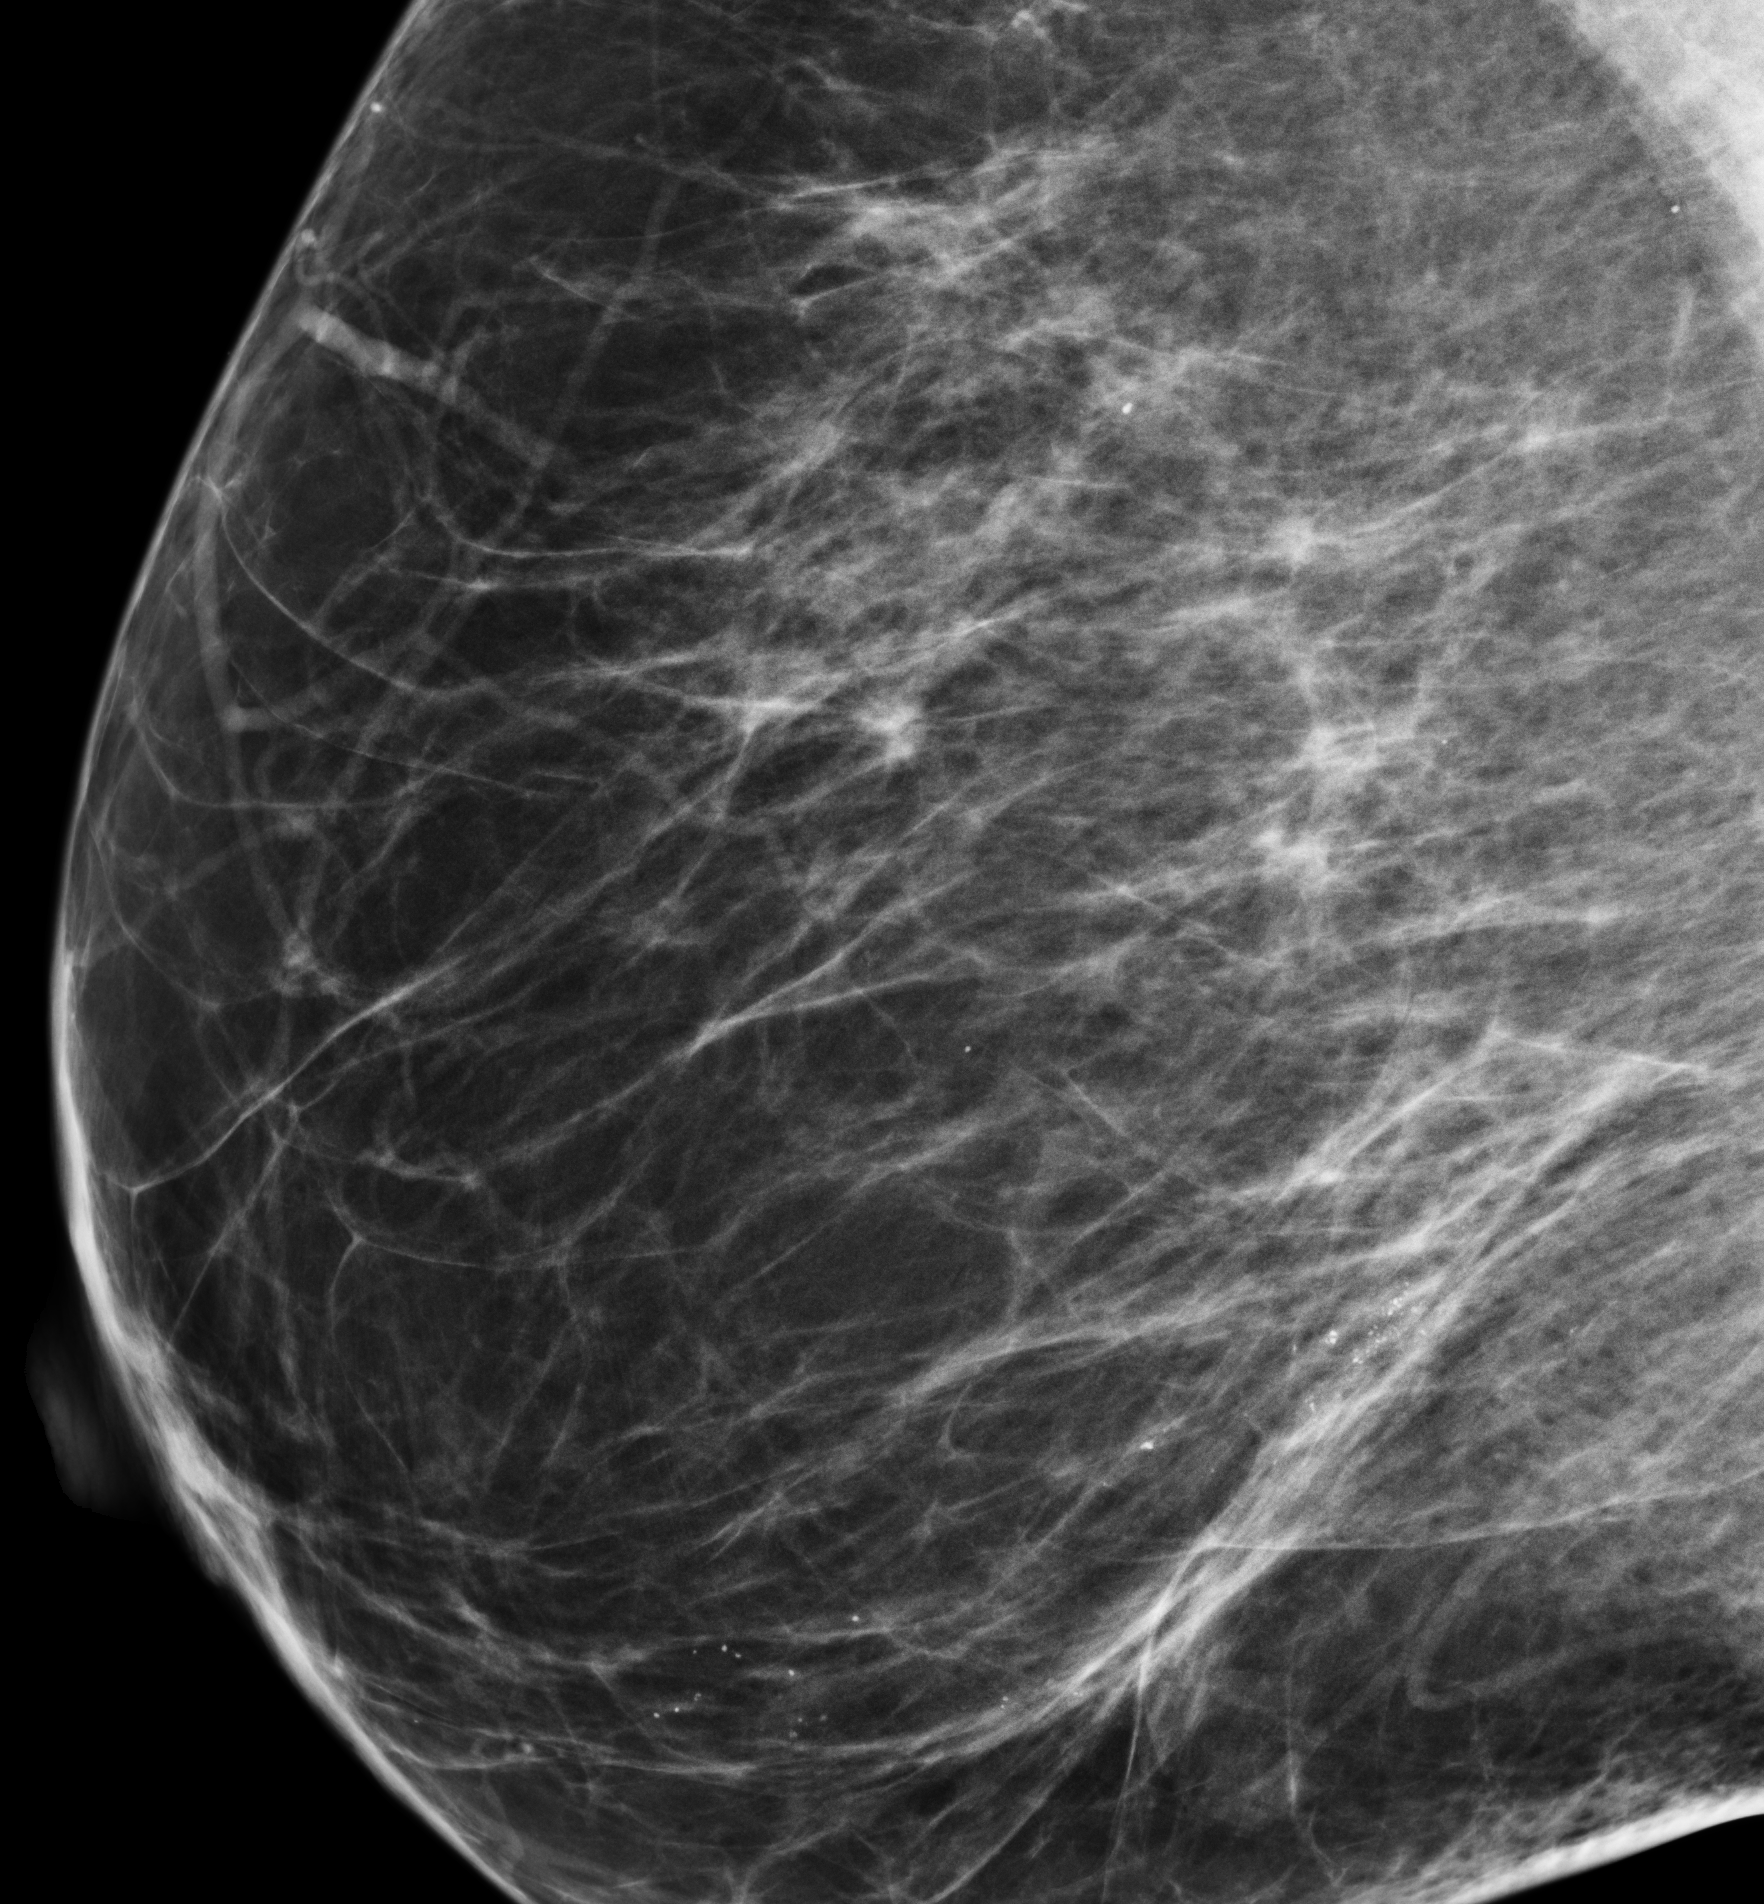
Cropped detail of a digital mammogram.
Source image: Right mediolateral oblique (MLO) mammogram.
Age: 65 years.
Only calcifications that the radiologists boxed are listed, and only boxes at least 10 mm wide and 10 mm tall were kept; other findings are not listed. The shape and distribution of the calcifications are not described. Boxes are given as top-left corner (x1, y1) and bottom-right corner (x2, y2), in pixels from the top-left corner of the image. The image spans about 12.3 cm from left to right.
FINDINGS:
In the image, one box marks microcalcifications, at {"x1": 442, "y1": 1231, "x2": 1487, "y2": 1825}.
The box measures about 73 x 42 mm (width x height).